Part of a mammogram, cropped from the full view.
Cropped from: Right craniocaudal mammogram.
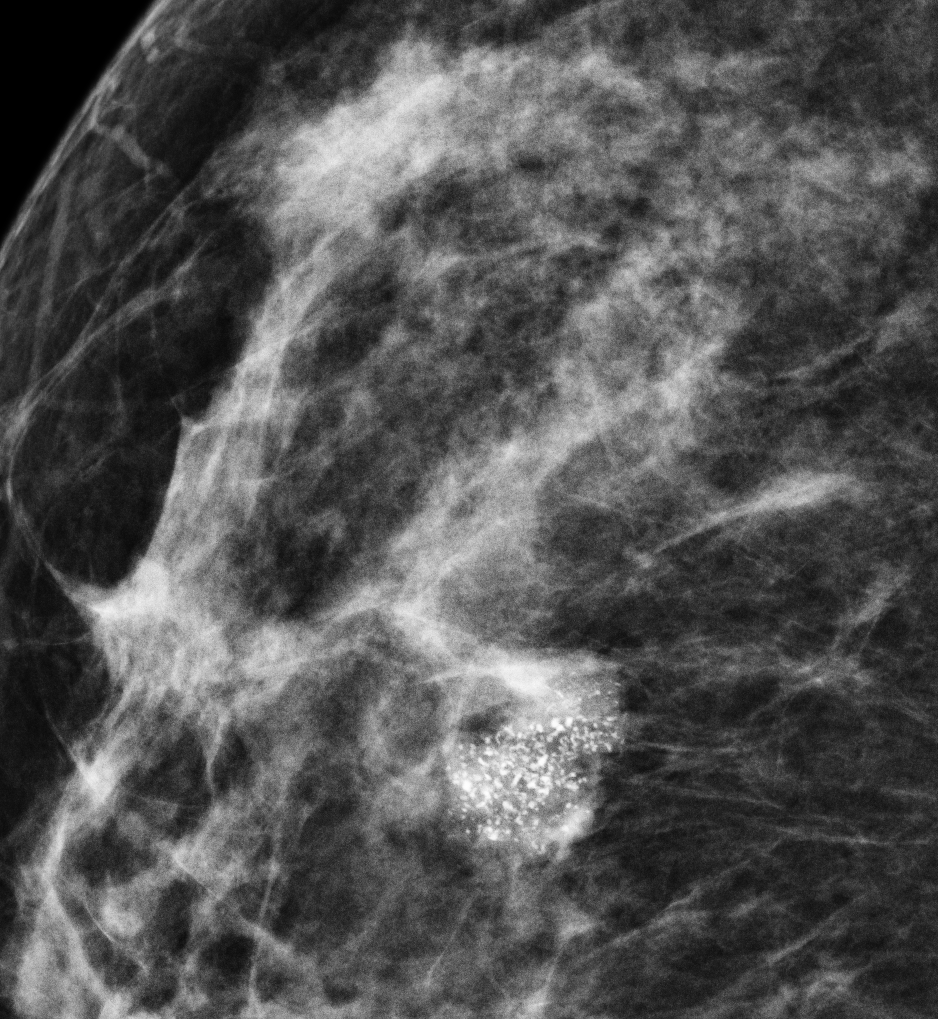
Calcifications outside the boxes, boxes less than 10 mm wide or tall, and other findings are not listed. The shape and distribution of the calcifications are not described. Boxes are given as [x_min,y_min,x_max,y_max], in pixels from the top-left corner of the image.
{"finding": "calcifications", "boxes": [[402,632,666,890]]}